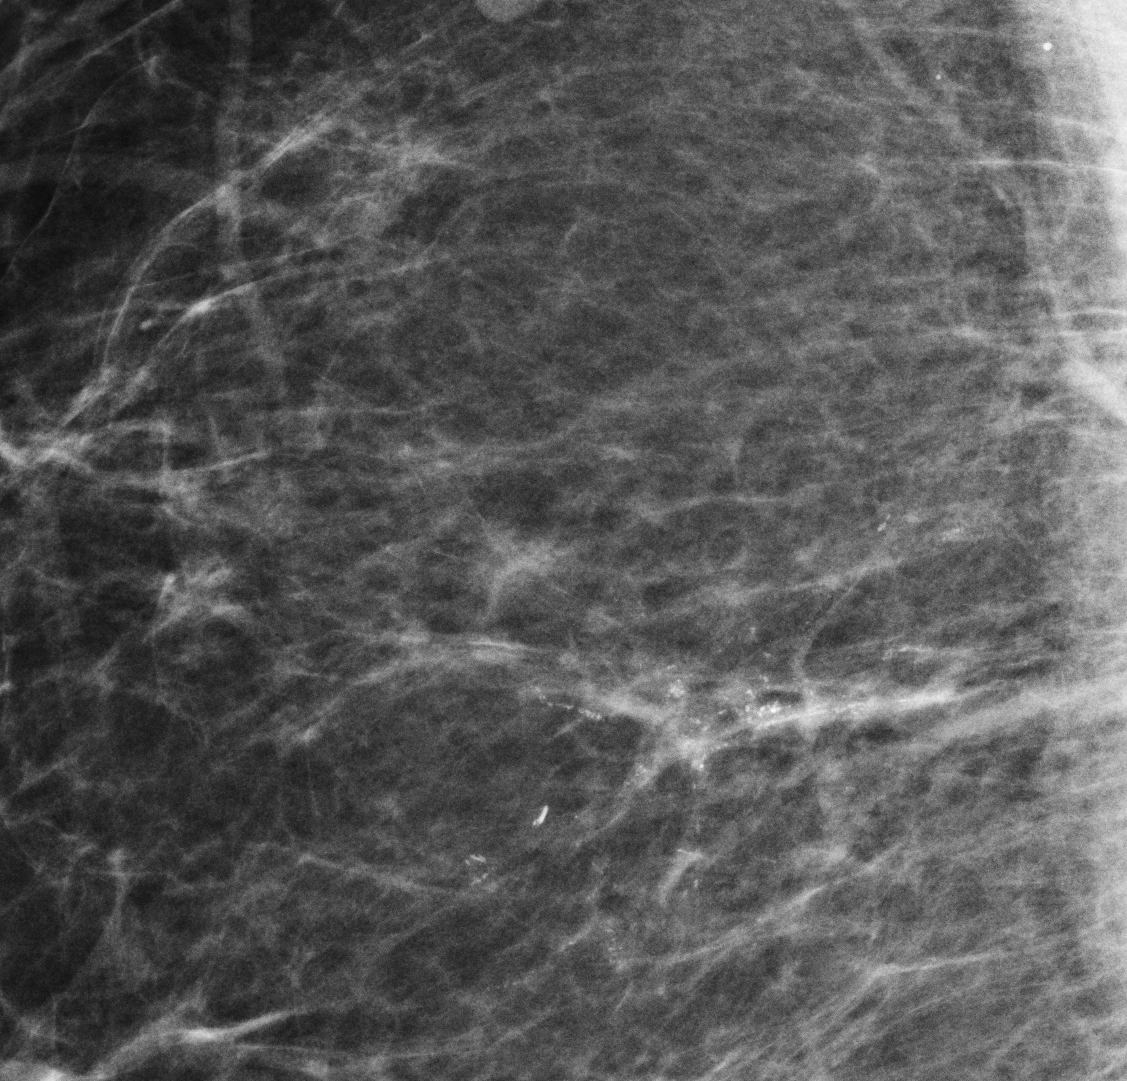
Close-up crop from a mammogram.
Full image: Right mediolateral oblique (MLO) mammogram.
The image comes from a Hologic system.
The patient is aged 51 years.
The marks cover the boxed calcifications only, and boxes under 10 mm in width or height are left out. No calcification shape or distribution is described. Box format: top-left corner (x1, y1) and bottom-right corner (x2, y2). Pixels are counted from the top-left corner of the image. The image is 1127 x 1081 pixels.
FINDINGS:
The radiologists marked microcalcifications: {"x1": 466, "y1": 535, "x2": 904, "y2": 893}.